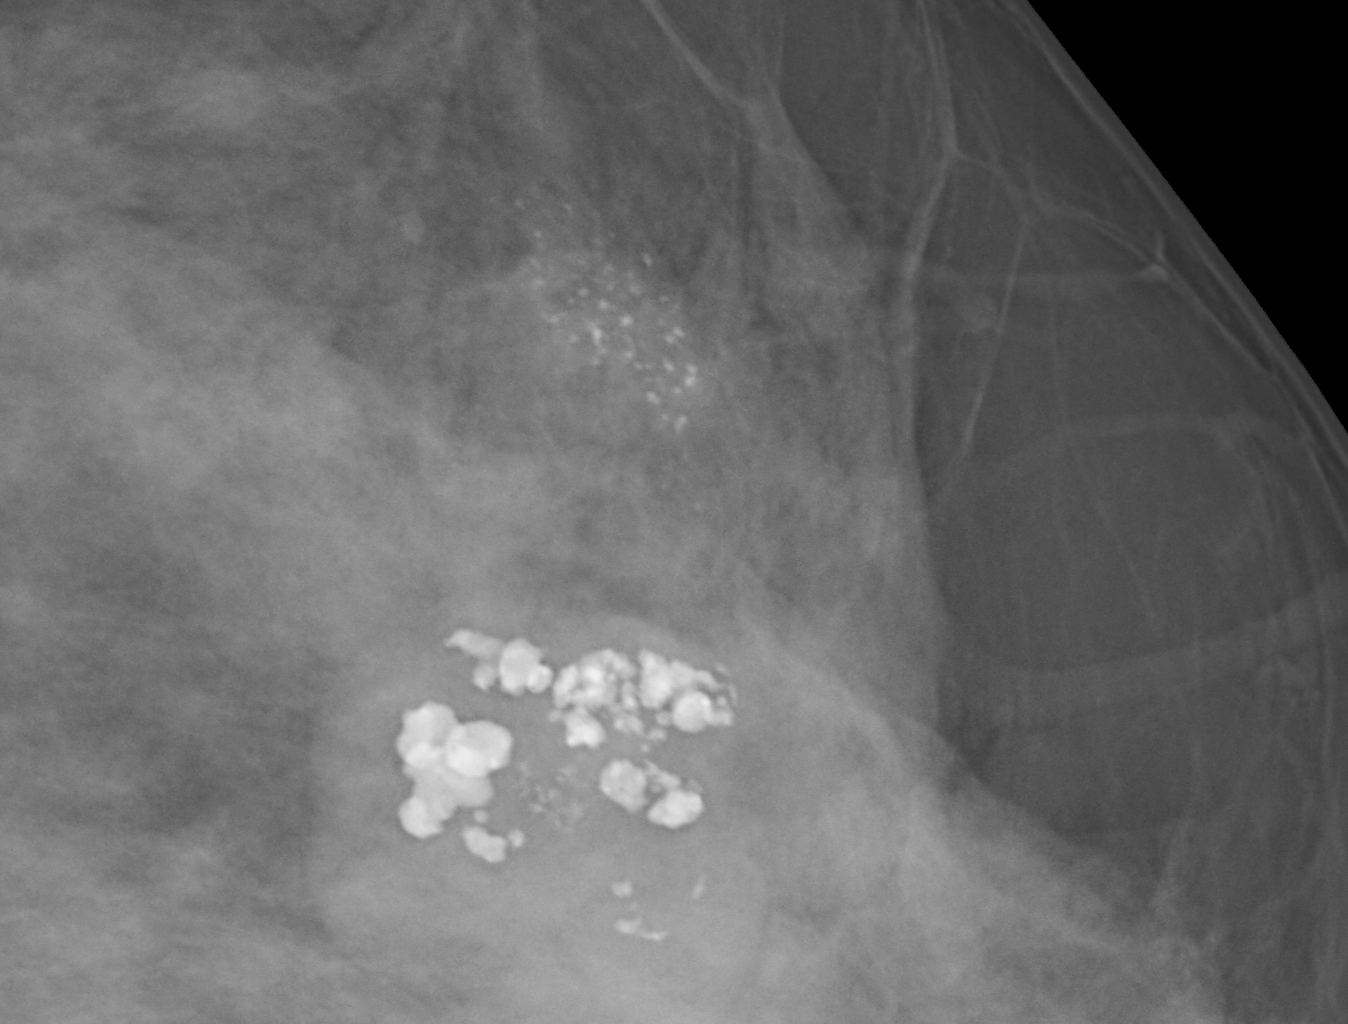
Cropped detail of a digital mammogram.
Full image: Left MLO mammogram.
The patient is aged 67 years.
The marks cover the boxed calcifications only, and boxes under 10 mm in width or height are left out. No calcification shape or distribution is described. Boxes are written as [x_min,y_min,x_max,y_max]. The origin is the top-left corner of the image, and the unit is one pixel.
{"finding": "calcifications", "boxes": [[463,197,749,499]]}